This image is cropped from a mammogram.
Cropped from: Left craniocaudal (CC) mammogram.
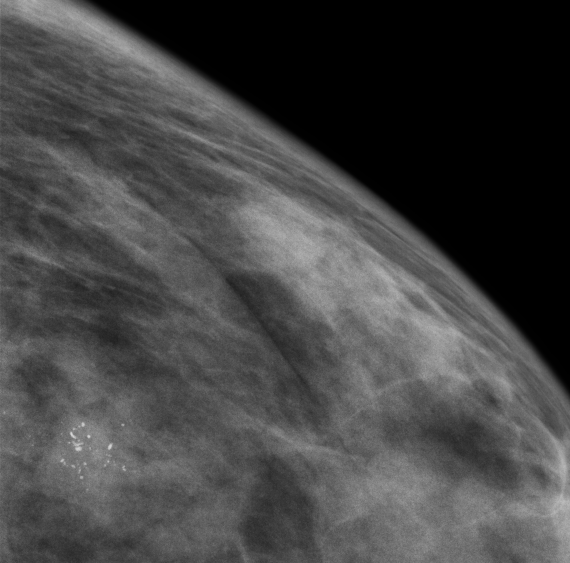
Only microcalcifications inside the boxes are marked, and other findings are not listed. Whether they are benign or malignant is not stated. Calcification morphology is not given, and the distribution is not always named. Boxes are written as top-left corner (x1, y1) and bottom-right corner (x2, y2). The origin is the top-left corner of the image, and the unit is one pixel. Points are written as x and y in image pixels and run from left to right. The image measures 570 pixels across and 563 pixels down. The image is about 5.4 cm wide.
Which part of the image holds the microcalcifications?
A microcalcification cluster is marked (one box): {"x1": 21, "y1": 398, "x2": 150, "y2": 505}.
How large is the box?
Size of the box: about 12 x 10 mm (width x height).
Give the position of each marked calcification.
Individual microcalcifications marked (19): {"x": 62, "y": 460}, {"x": 69, "y": 442}, {"x": 71, "y": 434}, {"x": 73, "y": 466}, {"x": 74, "y": 428}, {"x": 78, "y": 448}, {"x": 79, "y": 470}, {"x": 81, "y": 477}, {"x": 83, "y": 424}, {"x": 85, "y": 463}, {"x": 87, "y": 489}, {"x": 88, "y": 436}, {"x": 90, "y": 448}, {"x": 105, "y": 465}, {"x": 108, "y": 461}, {"x": 109, "y": 455}, {"x": 110, "y": 446}, {"x": 122, "y": 424}, {"x": 123, "y": 468}.